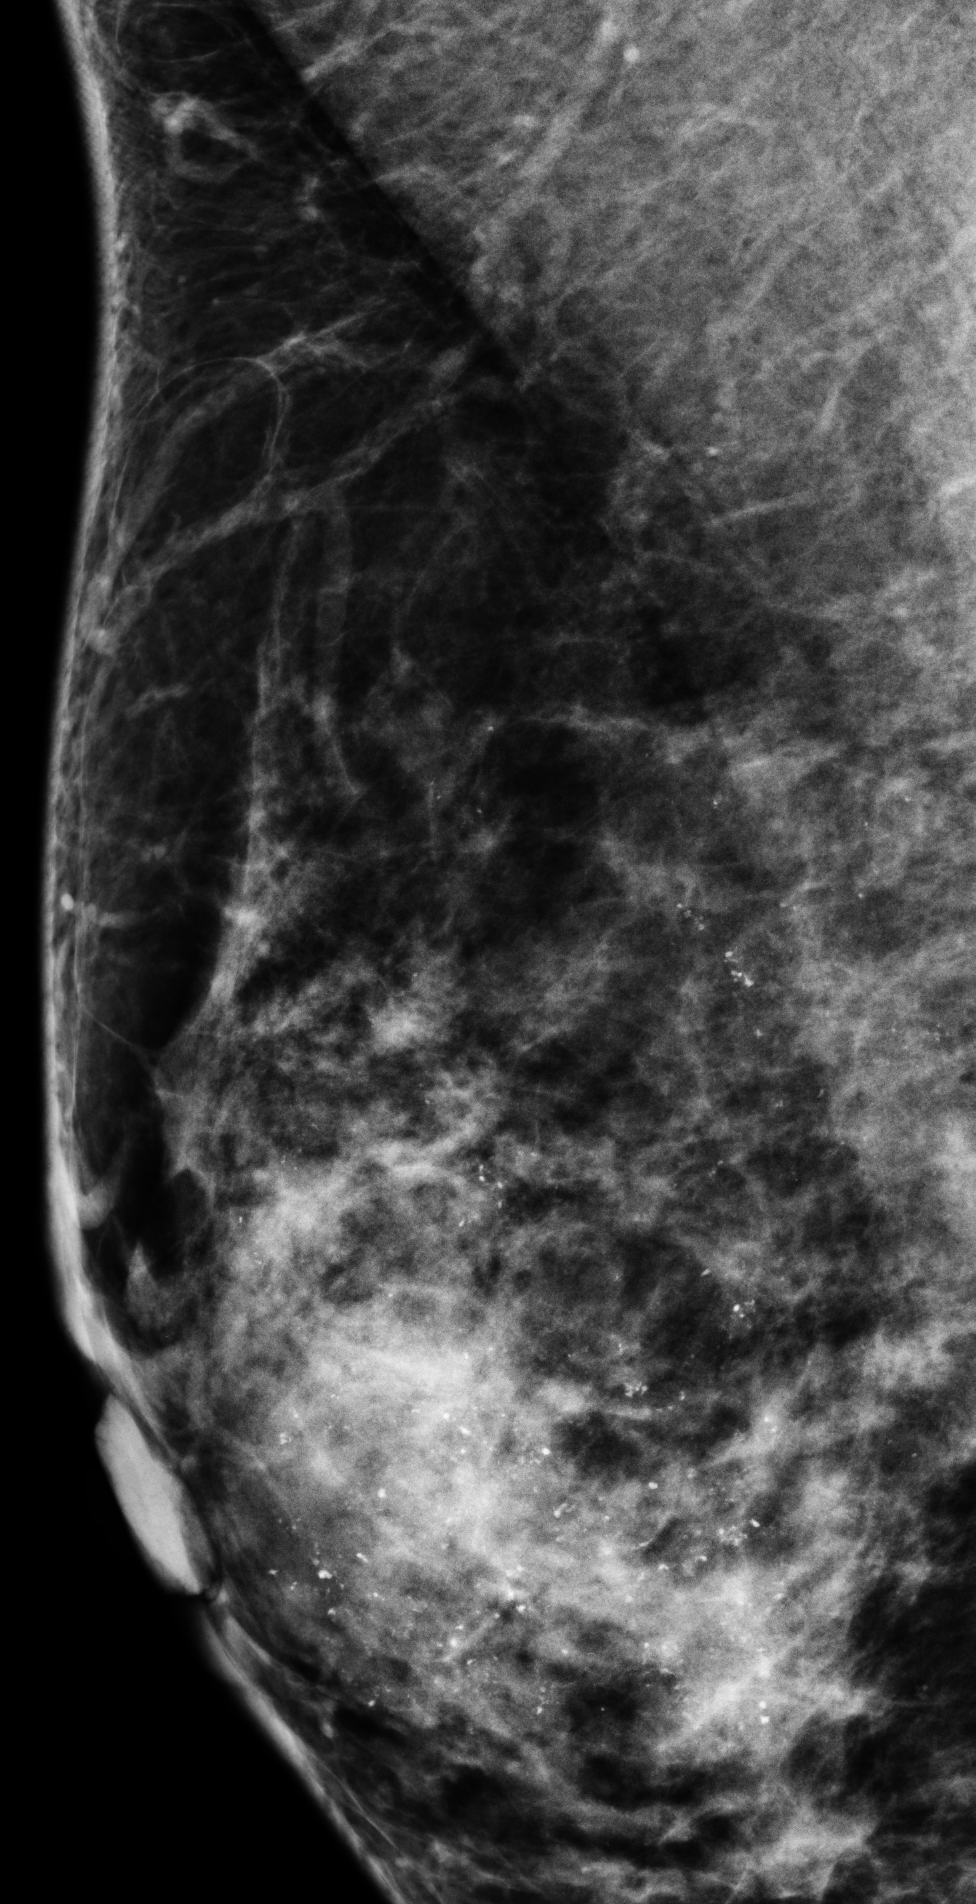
Cropped detail of a digital mammogram.
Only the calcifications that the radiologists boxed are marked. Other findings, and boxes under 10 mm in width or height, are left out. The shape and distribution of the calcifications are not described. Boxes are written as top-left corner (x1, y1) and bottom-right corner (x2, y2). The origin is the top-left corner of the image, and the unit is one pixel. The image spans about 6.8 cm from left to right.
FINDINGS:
Calcifications are marked (one box): (x1=201, y1=748, x2=947, y2=1859).
The box measures about 52 x 78 mm (width x height).